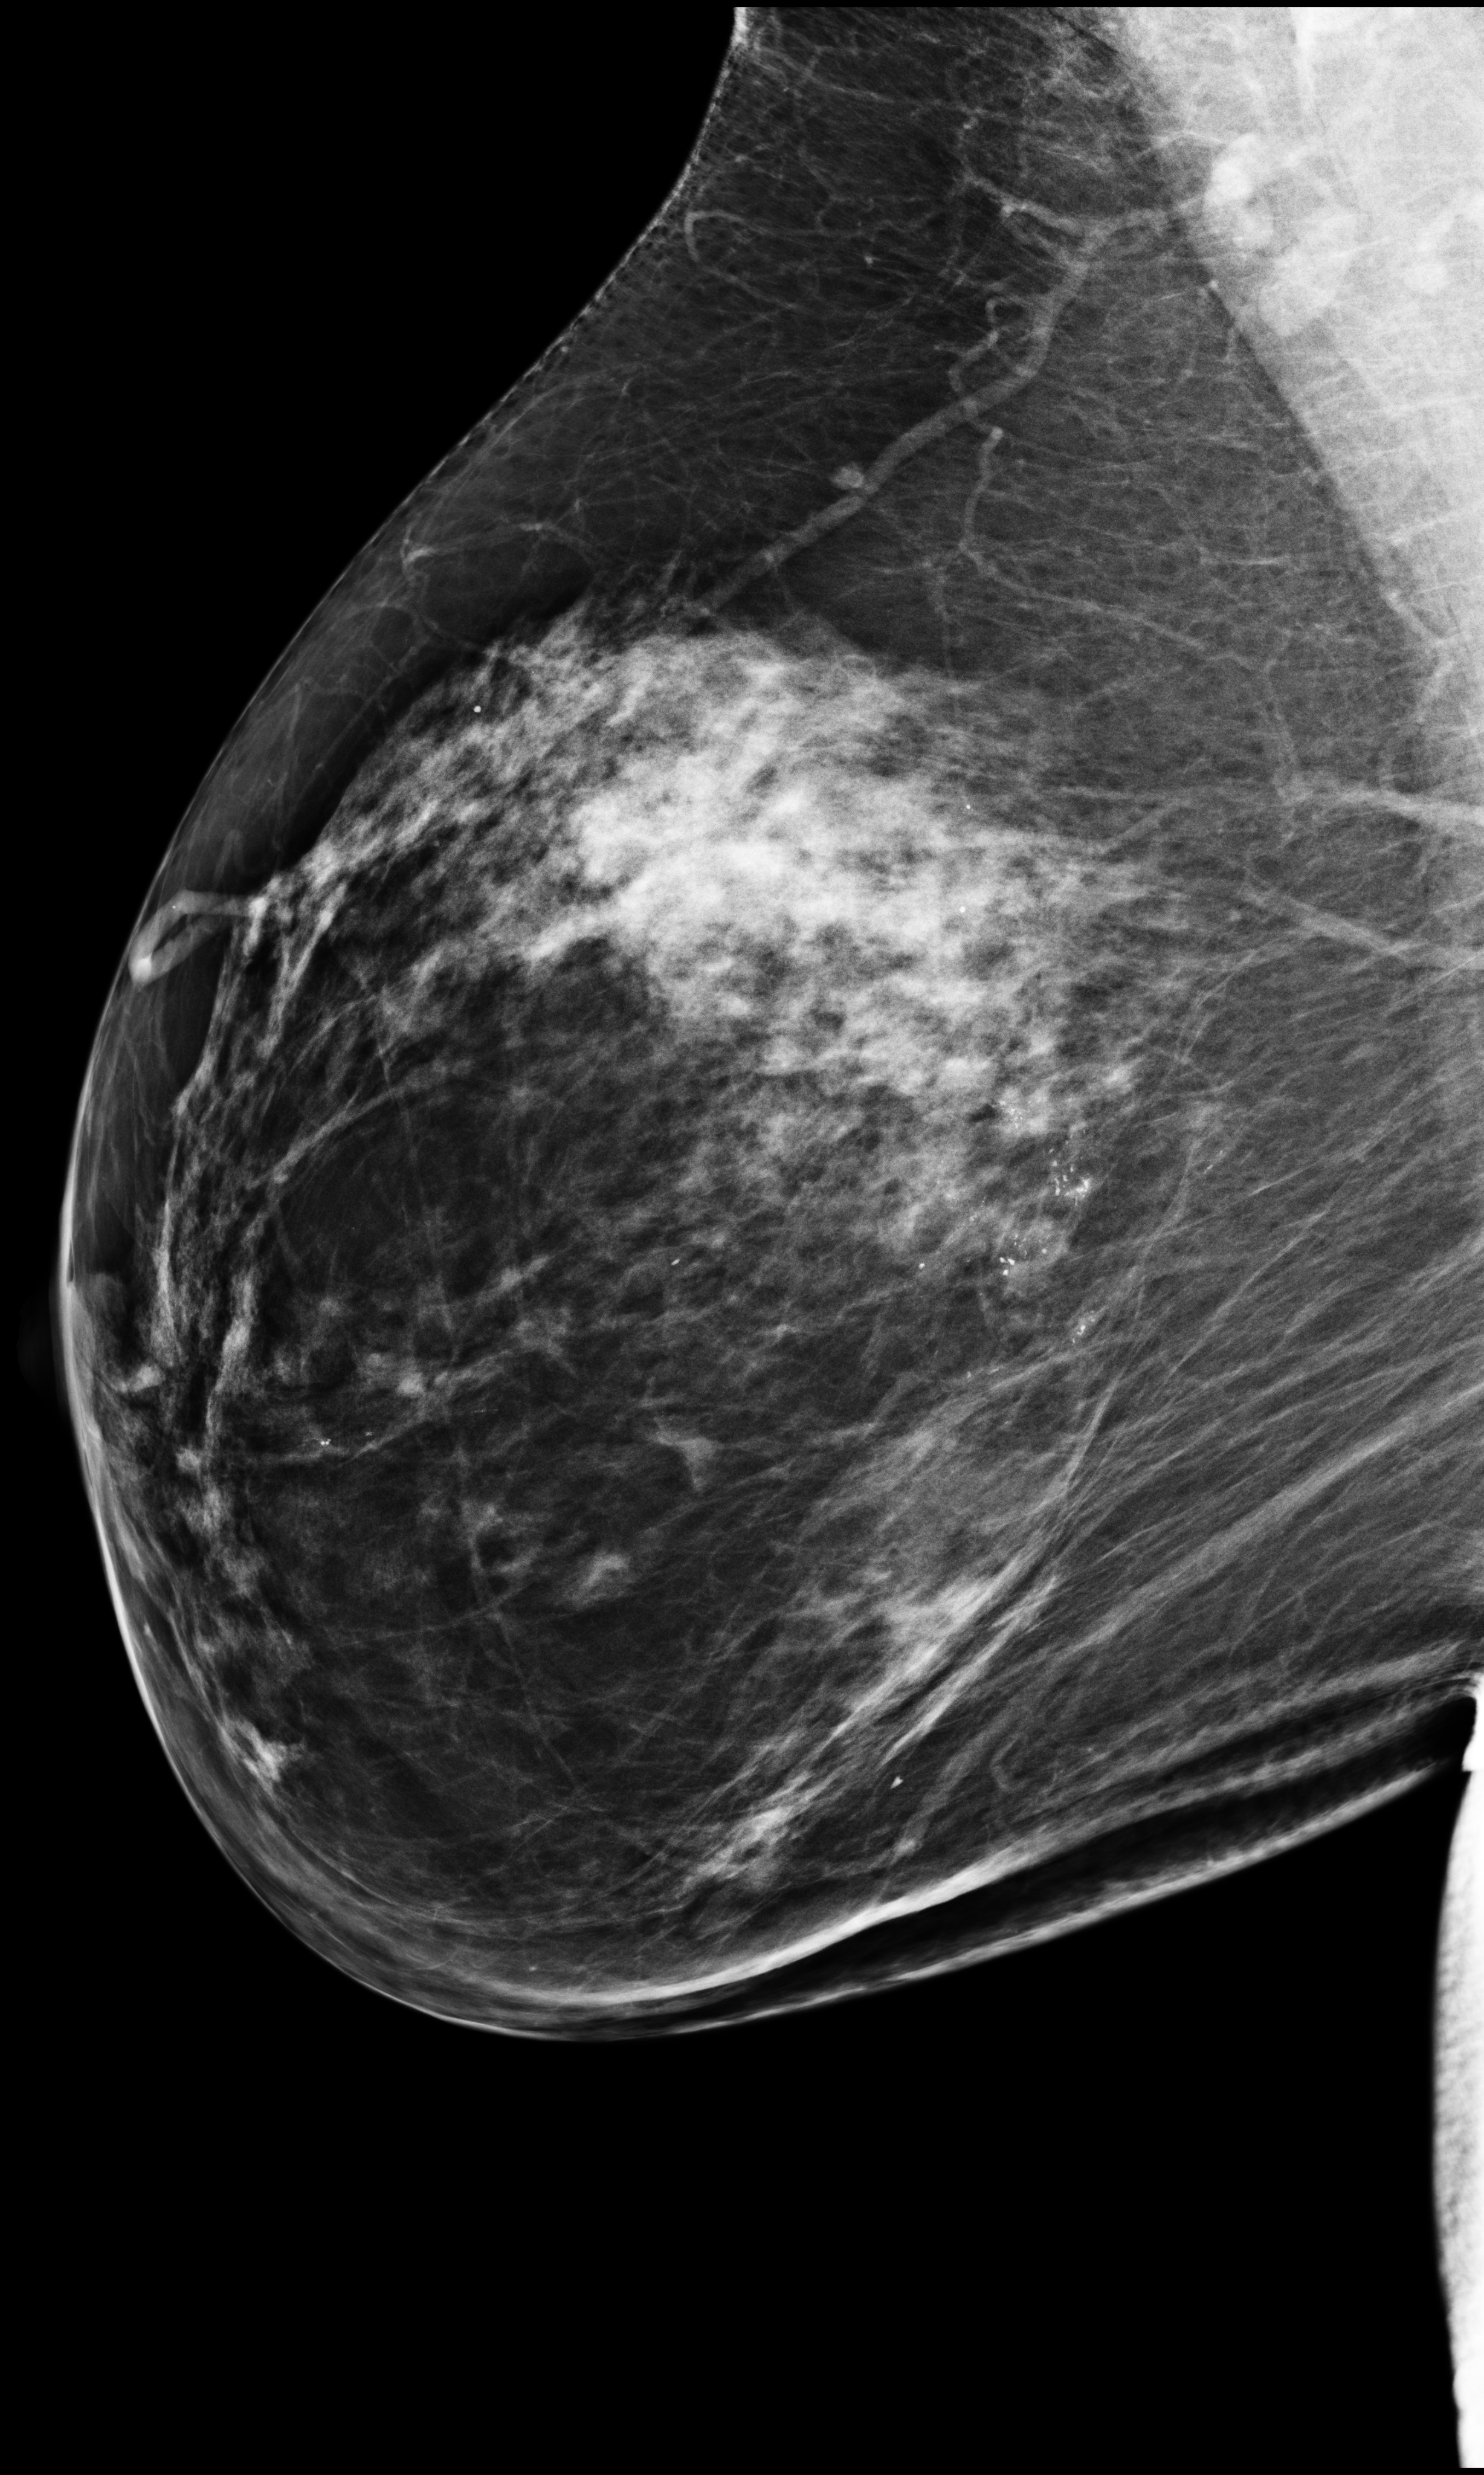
Mammogram of the right breast, MLO view.
The image comes from a Hologic system.
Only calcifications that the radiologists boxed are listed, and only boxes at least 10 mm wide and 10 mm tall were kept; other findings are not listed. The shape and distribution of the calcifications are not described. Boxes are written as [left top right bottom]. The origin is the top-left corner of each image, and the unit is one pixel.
Calcifications are marked in image 1 (one box): [963 1140 1127 1349].
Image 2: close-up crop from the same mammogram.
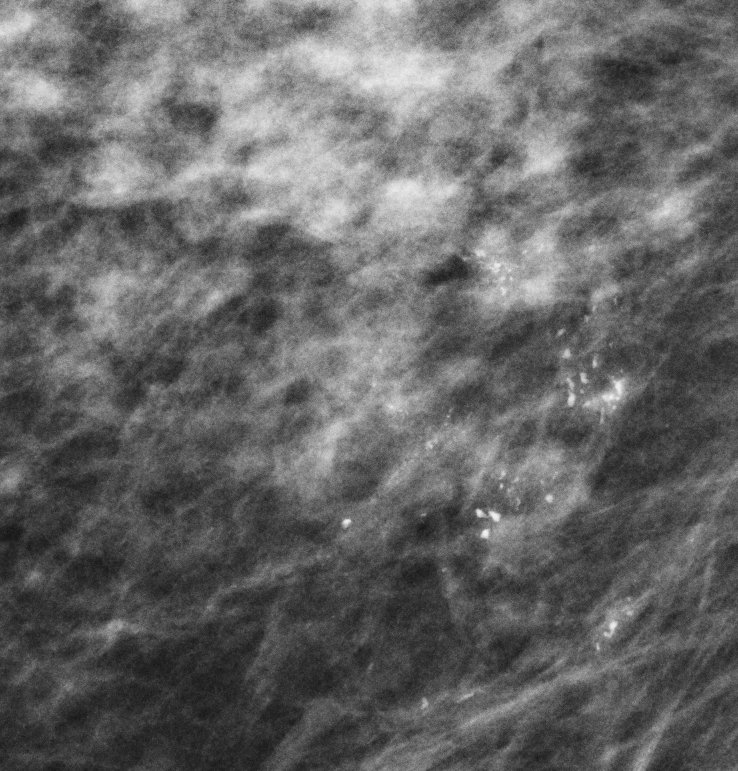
In image 2, the box around the marked calcifications lies at [415 314 686 661].